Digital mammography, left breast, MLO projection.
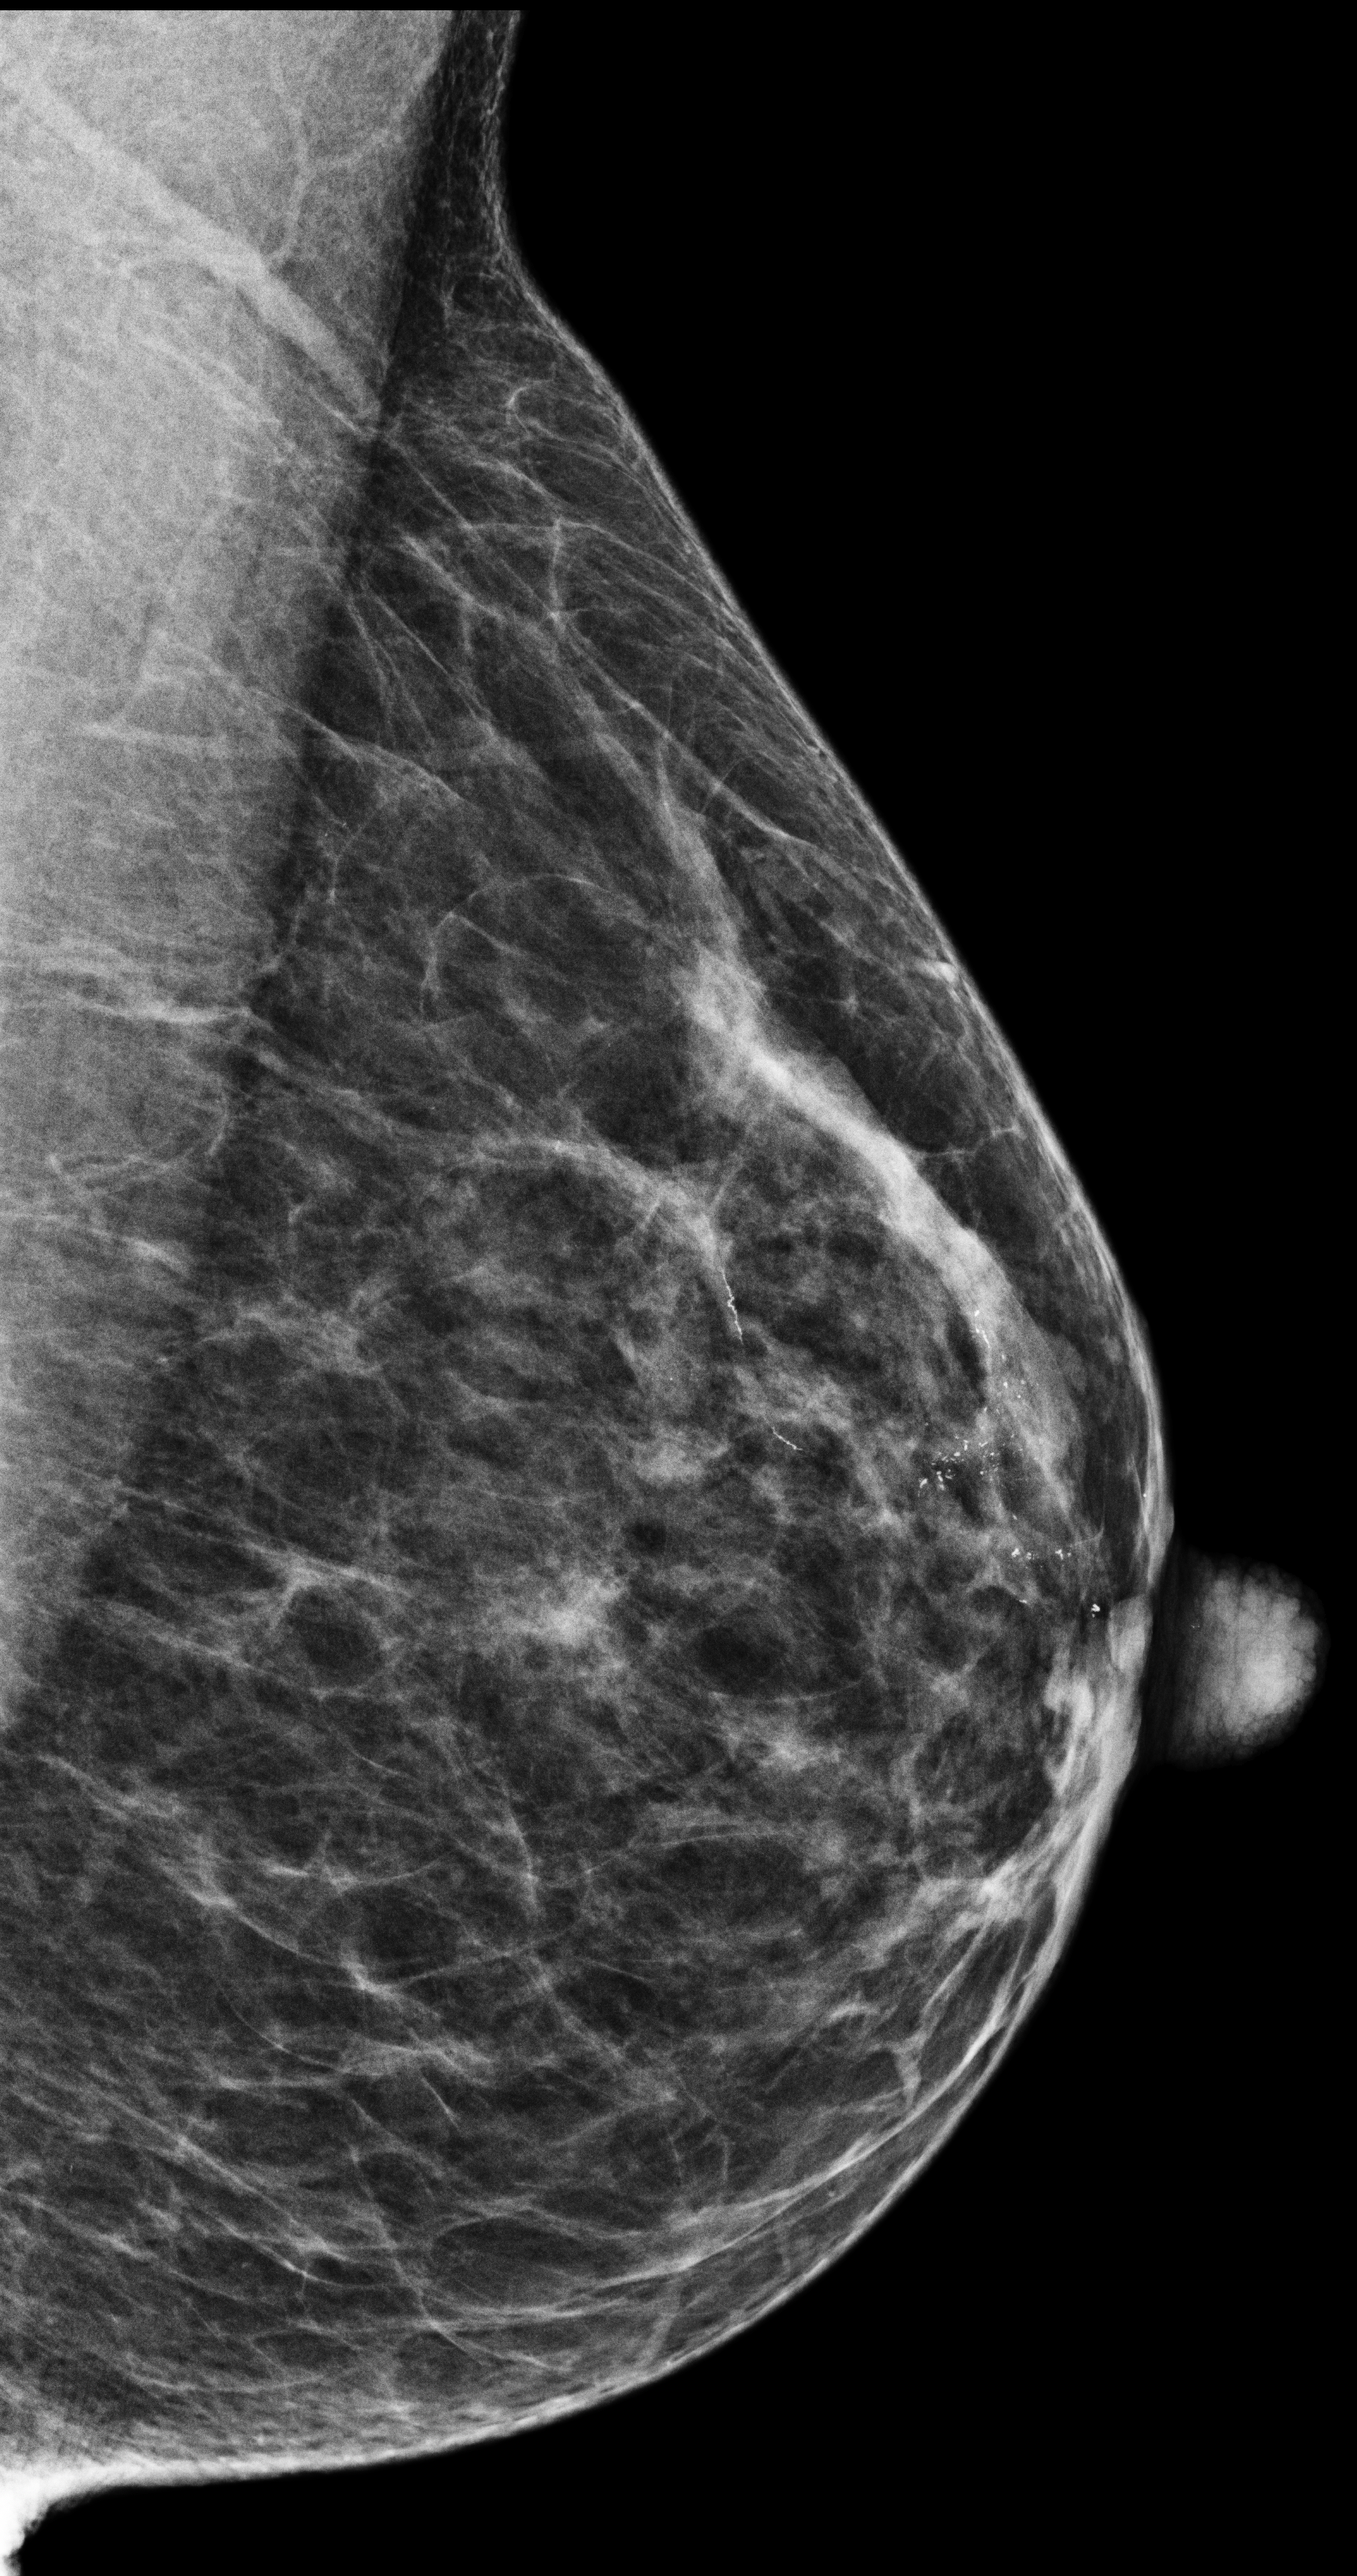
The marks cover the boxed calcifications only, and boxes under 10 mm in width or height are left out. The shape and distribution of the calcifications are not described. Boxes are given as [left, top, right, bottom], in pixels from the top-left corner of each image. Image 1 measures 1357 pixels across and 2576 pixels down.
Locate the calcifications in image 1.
Marked in image 1: calcifications, at [927, 1328, 1092, 1596].
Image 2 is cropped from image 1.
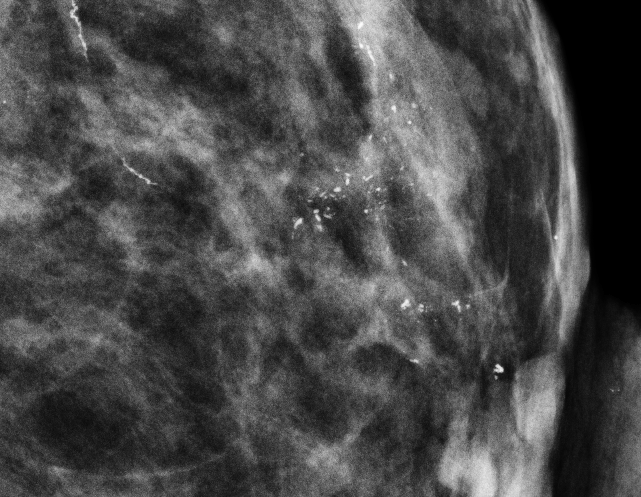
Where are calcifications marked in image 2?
In image 2, the box around the marked calcifications lies at [302, 43, 495, 355].